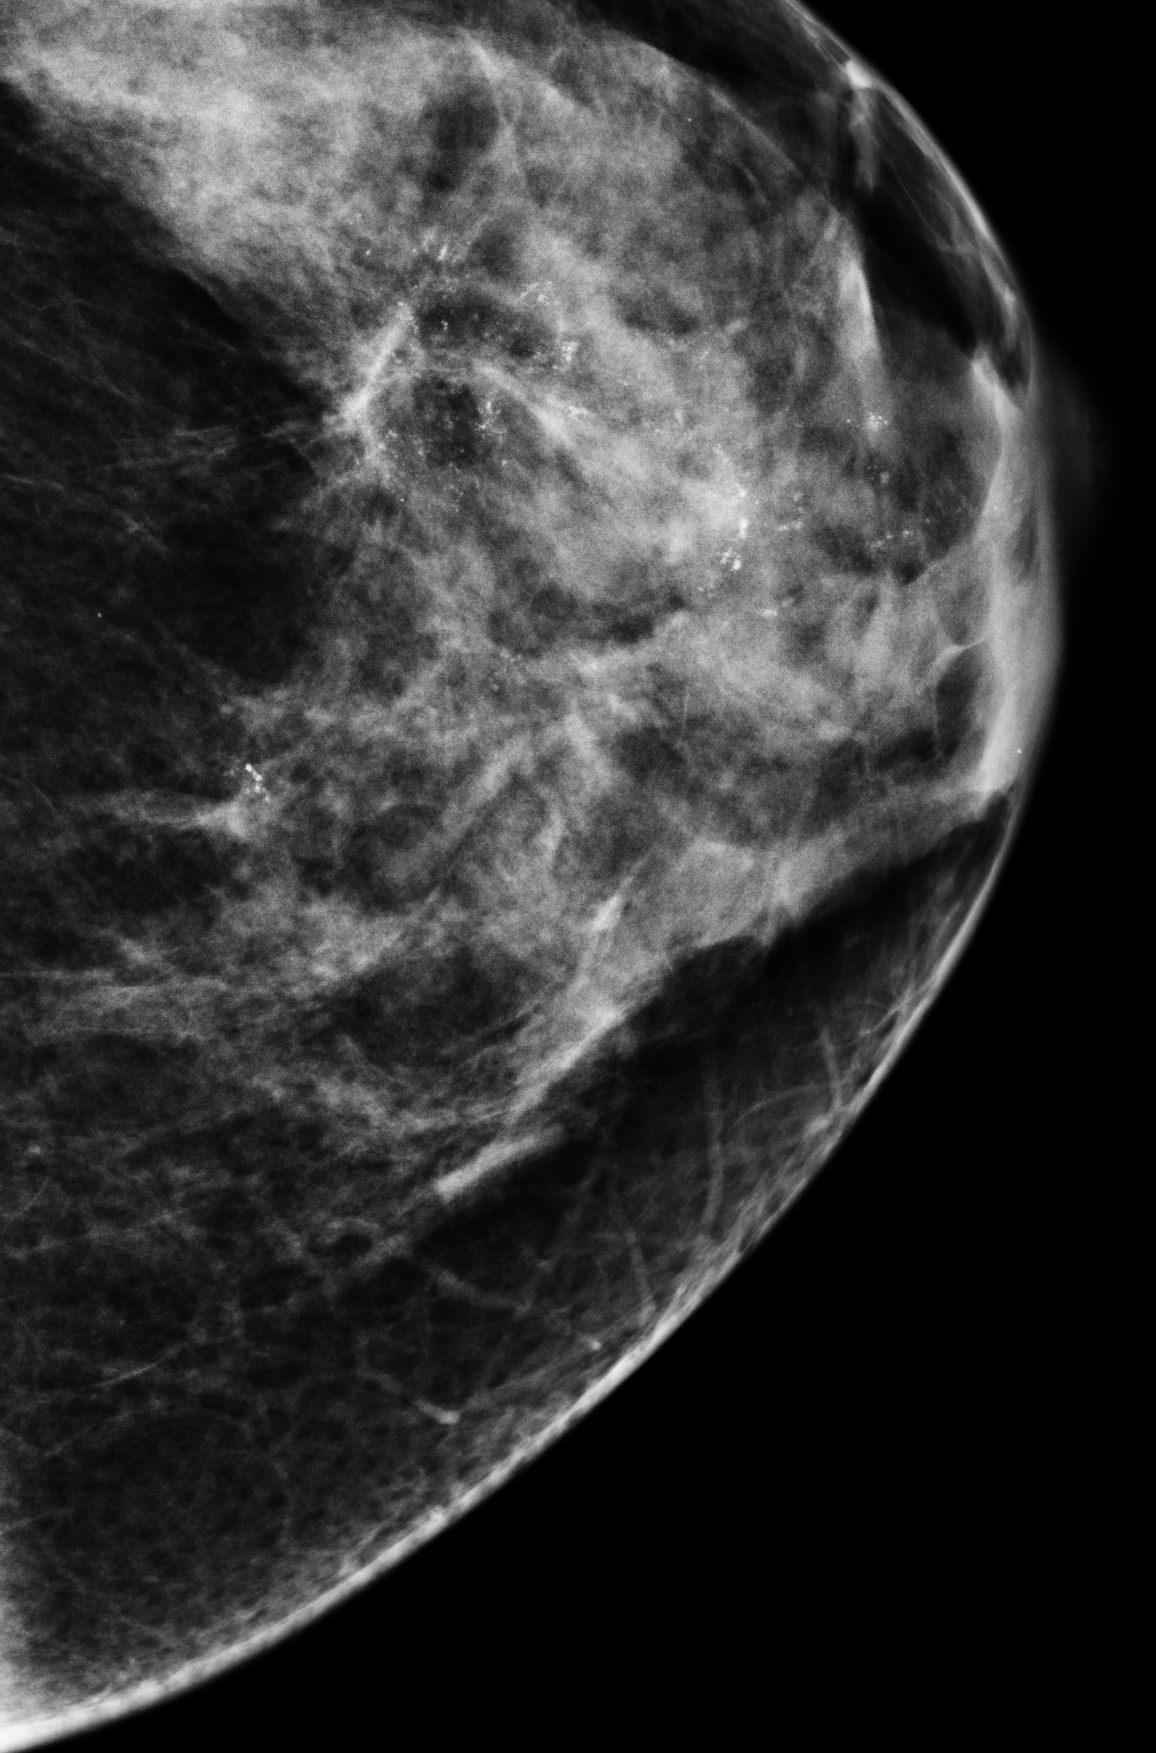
Close-up crop from a mammogram.
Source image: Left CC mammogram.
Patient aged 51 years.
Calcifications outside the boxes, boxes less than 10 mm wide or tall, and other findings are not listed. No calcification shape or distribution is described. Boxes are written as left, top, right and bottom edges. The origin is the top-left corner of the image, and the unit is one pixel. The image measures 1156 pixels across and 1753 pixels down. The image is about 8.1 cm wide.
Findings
In the image, two boxes mark calcifications, at {"left": 291, "top": 221, "right": 609, "bottom": 454} and {"left": 669, "top": 400, "right": 921, "bottom": 634}.
The boxes measure about 22 x 16 mm and 18 x 16 mm (width x height).